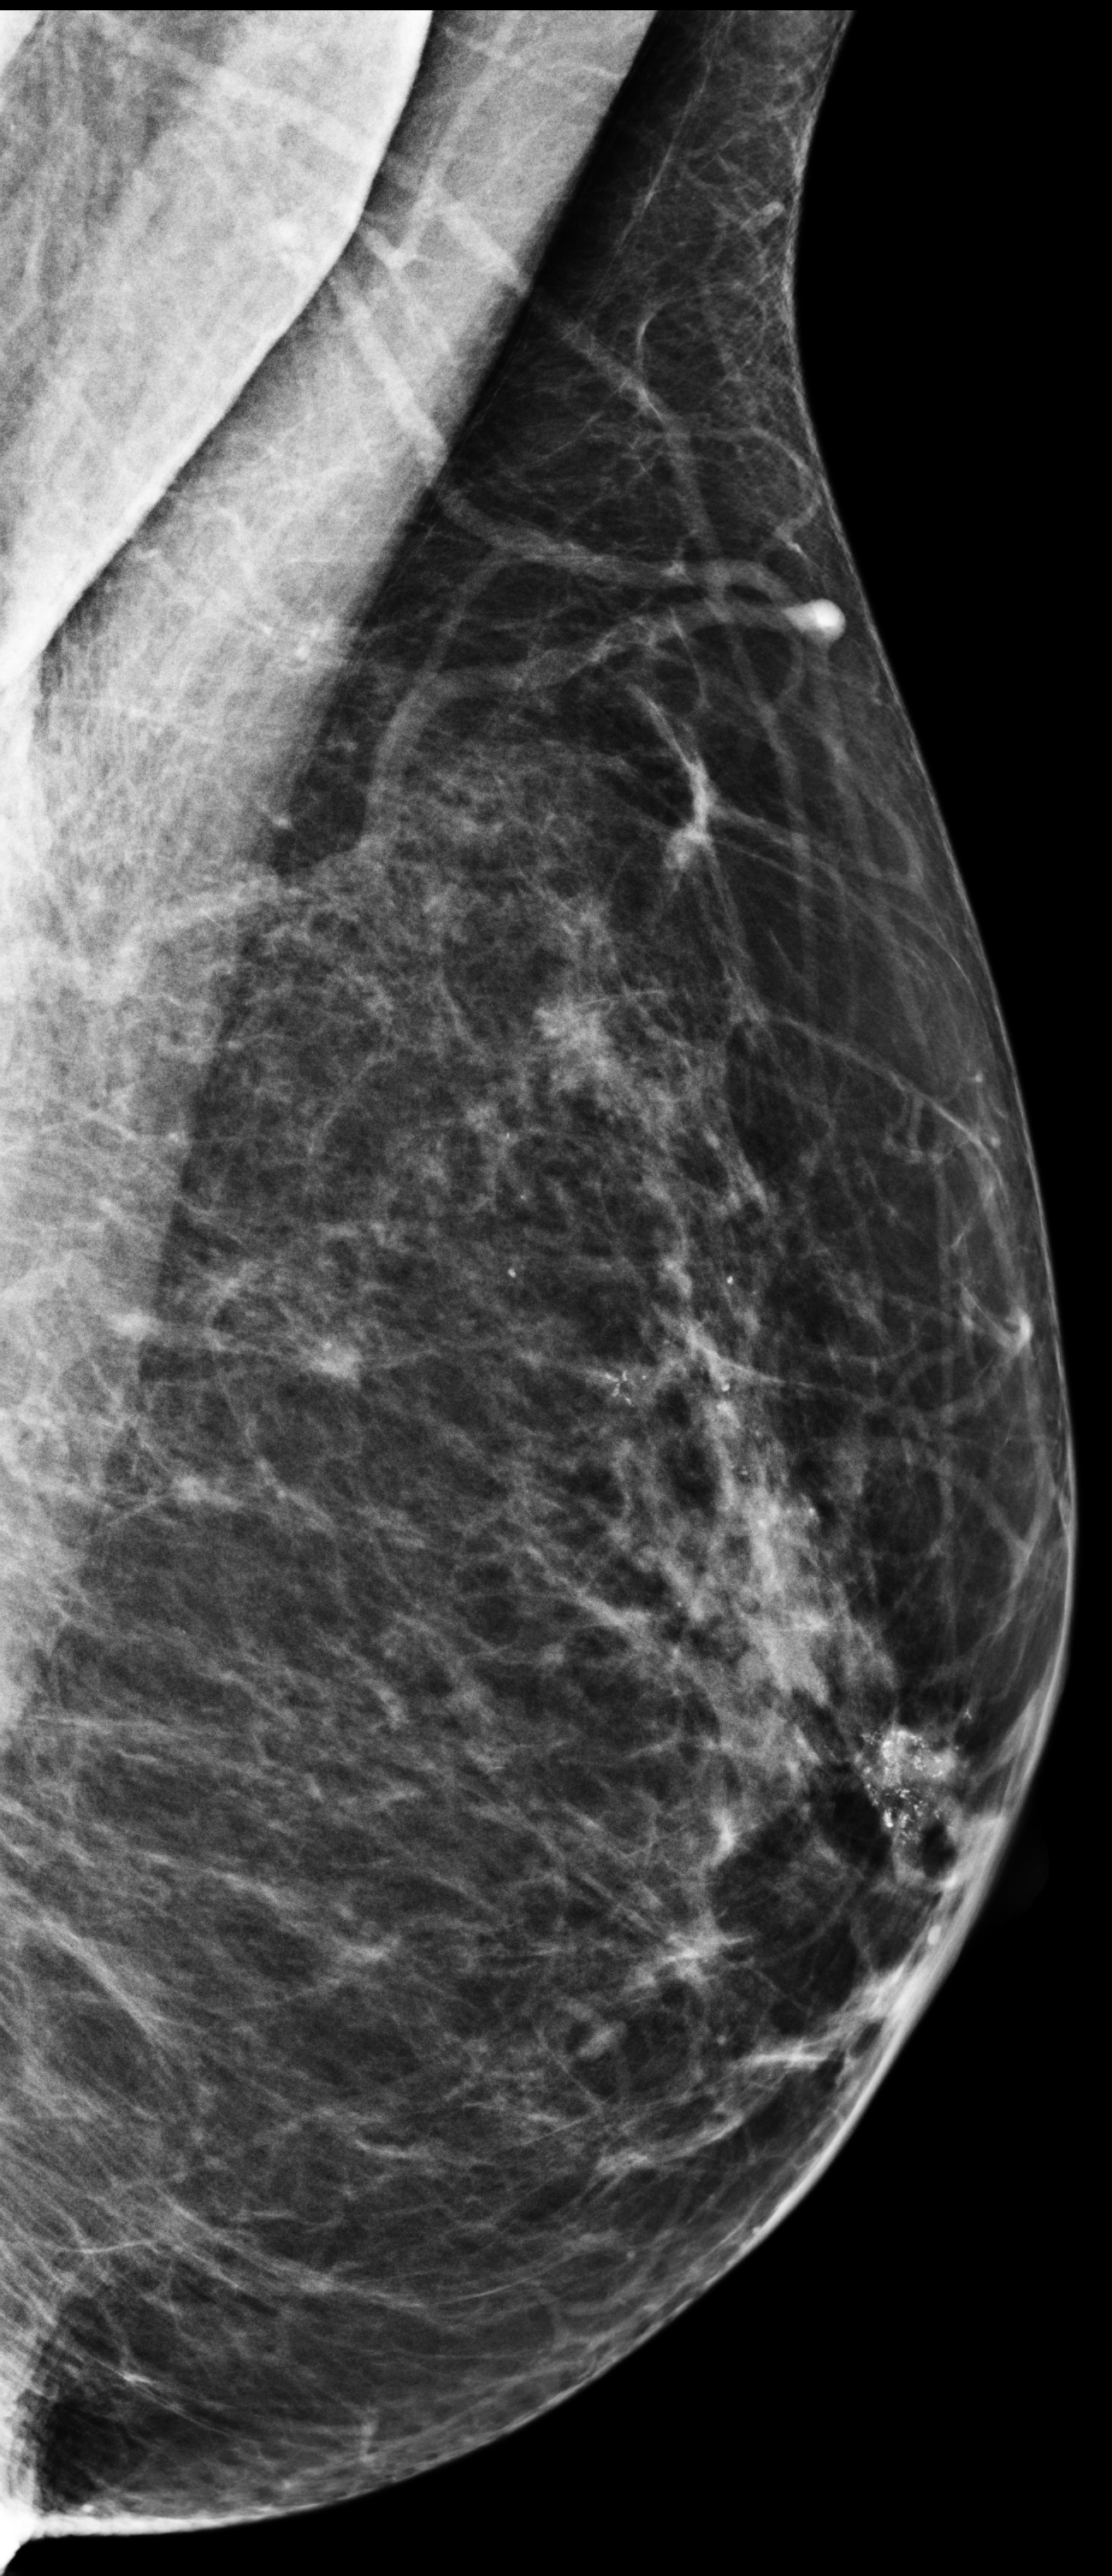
Mammogram of the left breast, MLO view.
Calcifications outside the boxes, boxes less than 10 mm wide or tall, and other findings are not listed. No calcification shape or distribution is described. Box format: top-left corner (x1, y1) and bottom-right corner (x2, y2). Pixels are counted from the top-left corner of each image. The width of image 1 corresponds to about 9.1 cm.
{"image": 1, "finding": "microcalcifications", "boxes": [{"x1": 592, "y1": 1267, "x2": 784, "y2": 1497}, {"x1": 827, "y1": 1674, "x2": 1000, "y2": 1914}], "box_sizes": ["16 x 19 mm", "14 x 20 mm"]}
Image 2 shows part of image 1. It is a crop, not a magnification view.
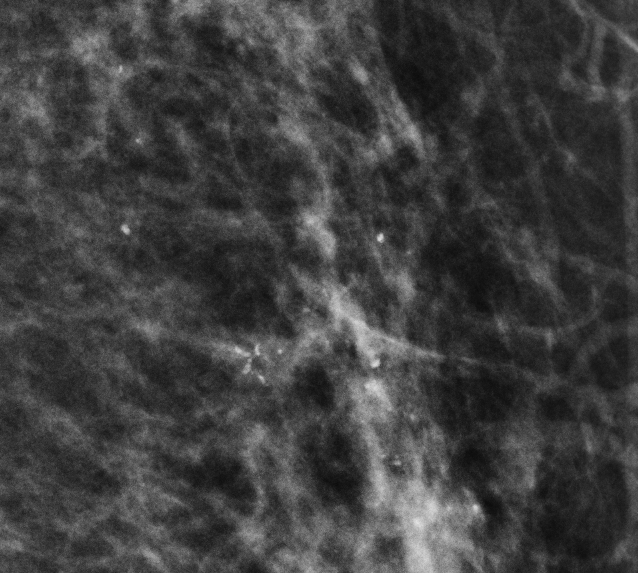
{"image": 2, "finding": "microcalcifications", "boxes": [{"x1": 219, "y1": 223, "x2": 443, "y2": 491}]}
{"image": 2, "shows_boxes_of_image_1": "first"}
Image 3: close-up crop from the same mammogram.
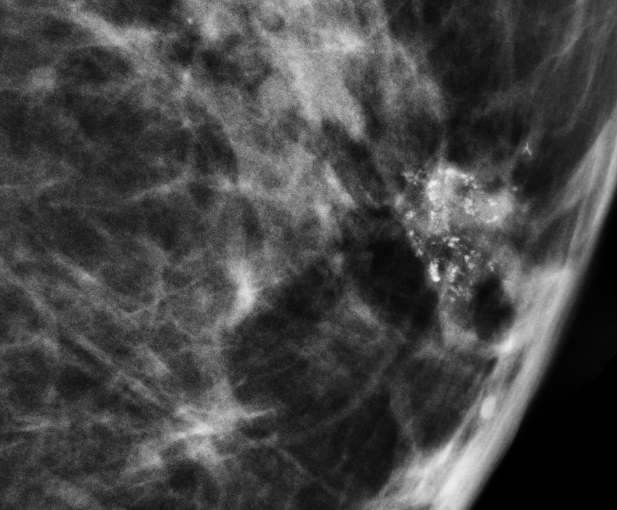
{"image": 3, "finding": "microcalcifications", "boxes": [{"x1": 363, "y1": 102, "x2": 565, "y2": 383}]}
{"image": 3, "shows_boxes_of_image_1": "second"}